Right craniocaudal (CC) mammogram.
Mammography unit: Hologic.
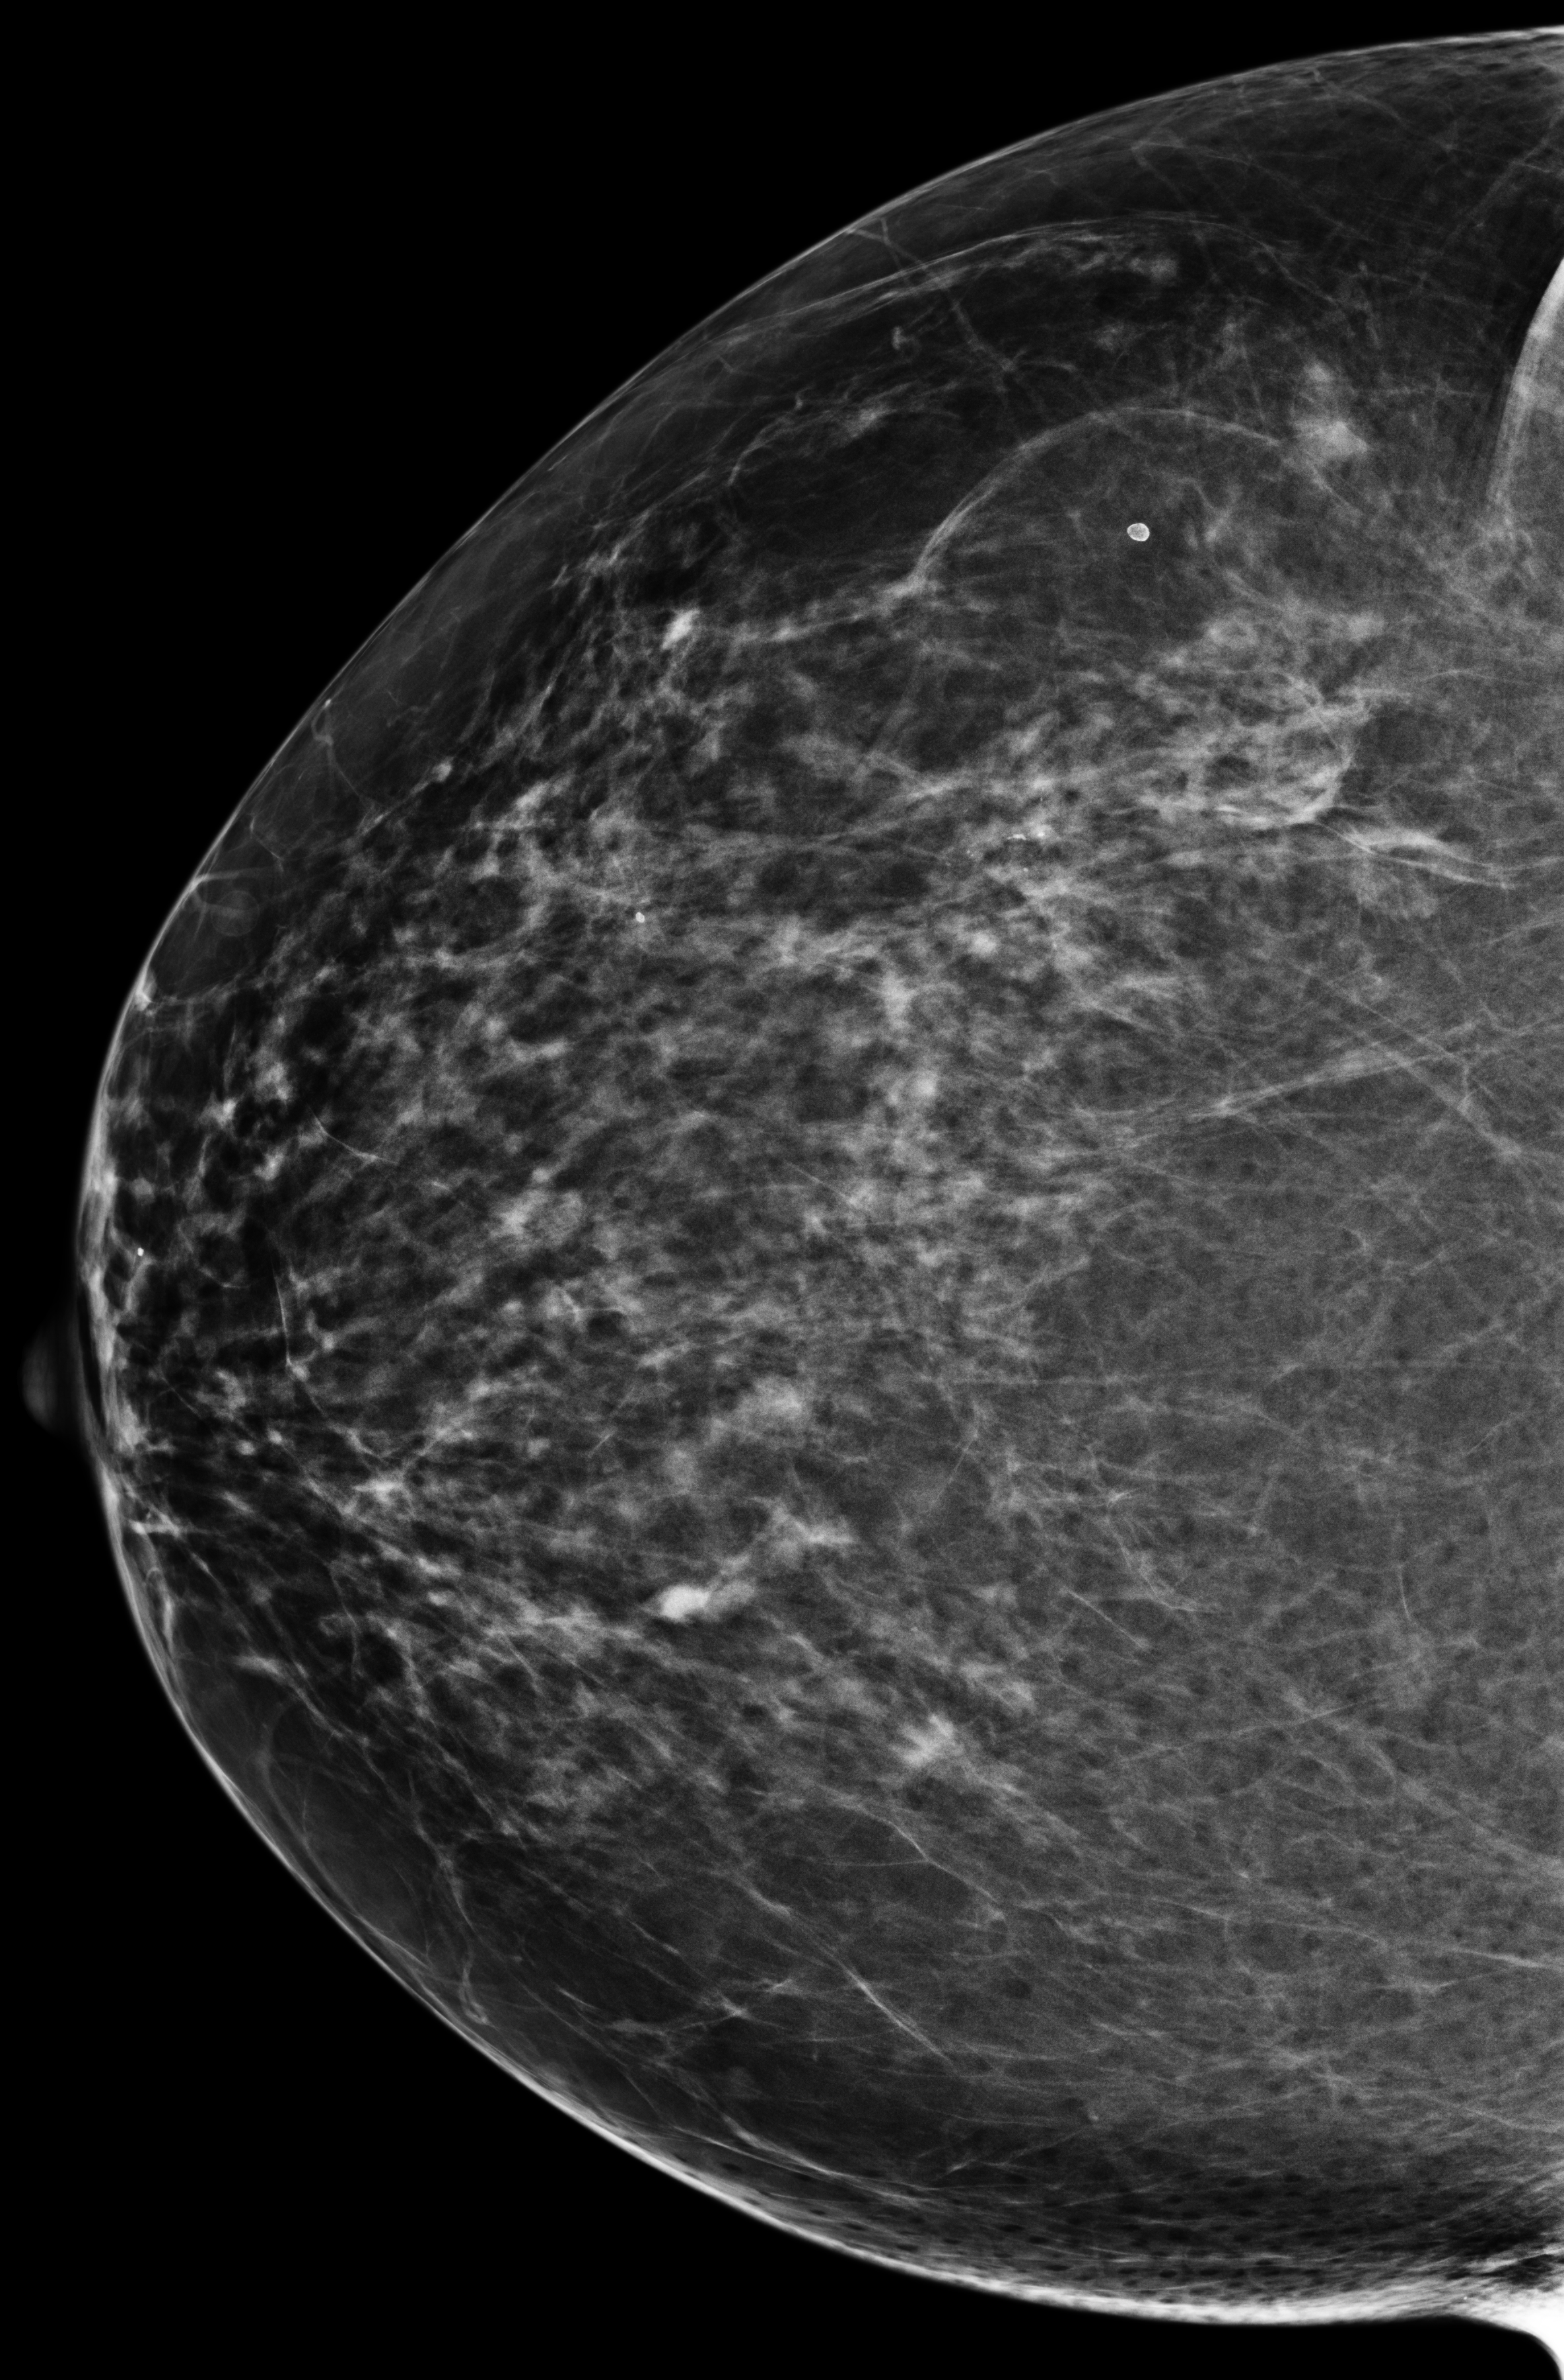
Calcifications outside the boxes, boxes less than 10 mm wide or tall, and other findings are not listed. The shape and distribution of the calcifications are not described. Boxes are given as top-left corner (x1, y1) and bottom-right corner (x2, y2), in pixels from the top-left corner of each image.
Calcifications are marked in image 1 (one box): (x1=943, y1=781, x2=1083, y2=969).
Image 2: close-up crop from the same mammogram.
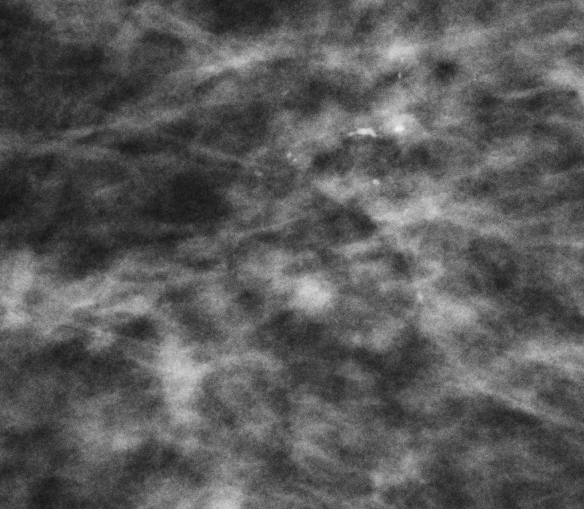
In image 2, the box around the marked calcifications lies at (x1=251, y1=48, x2=463, y2=333).